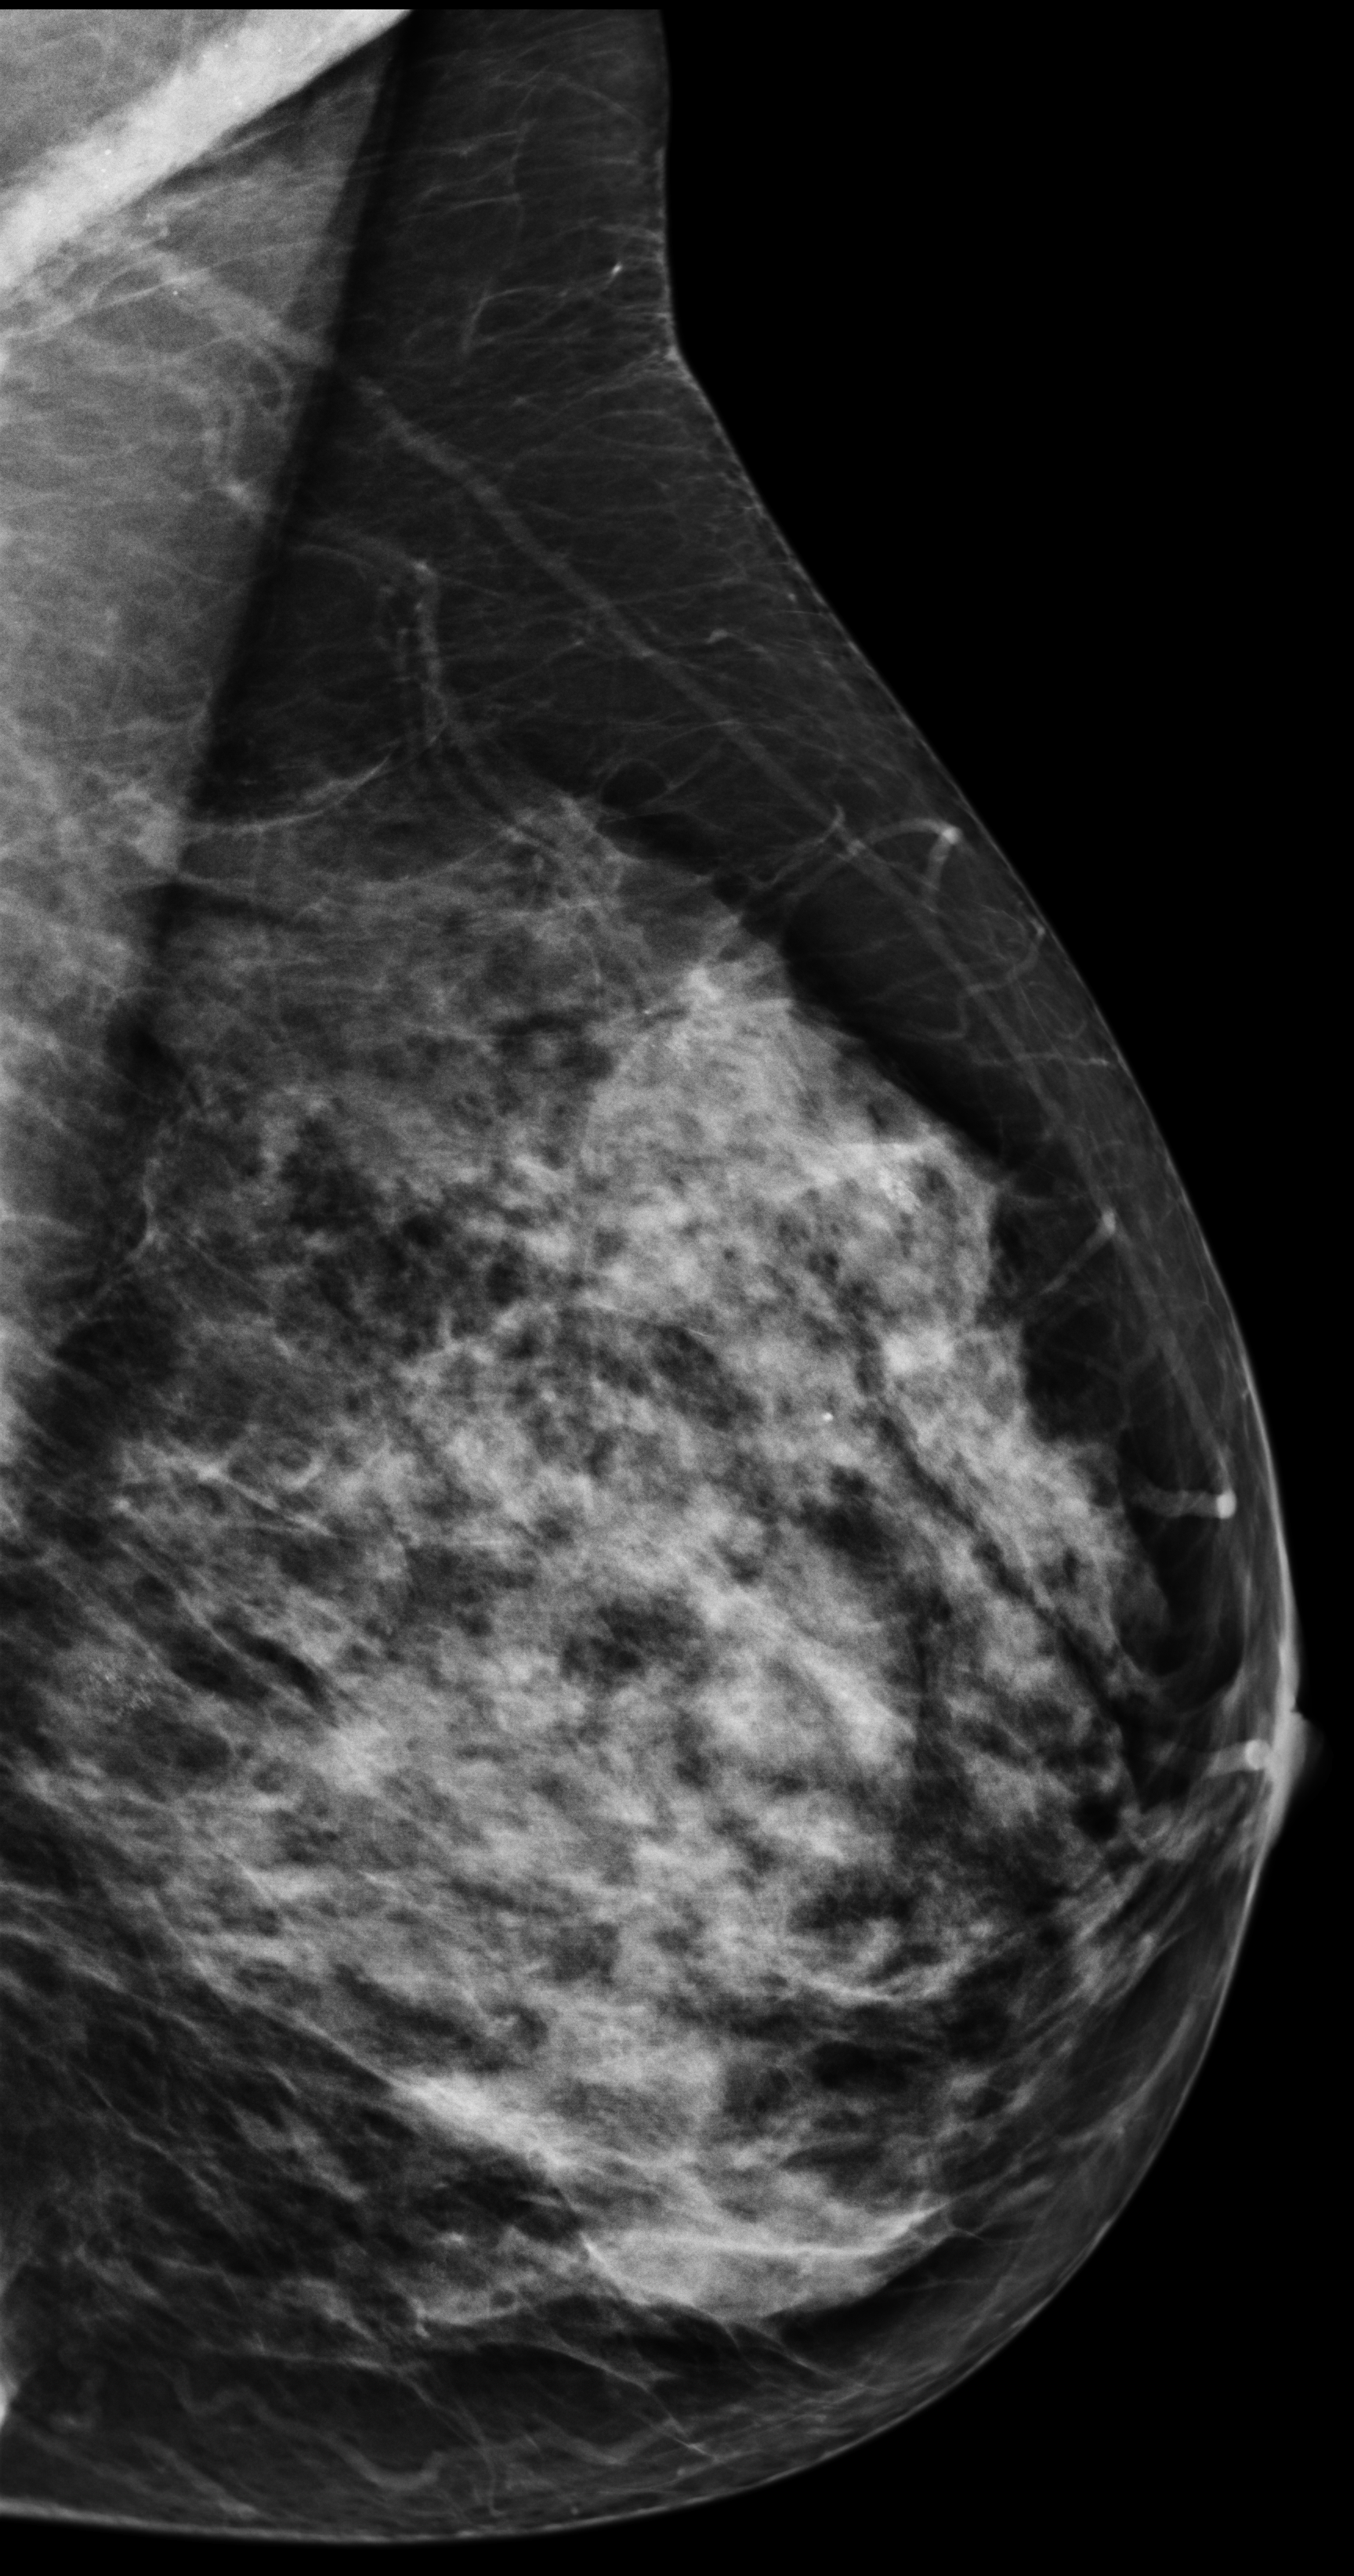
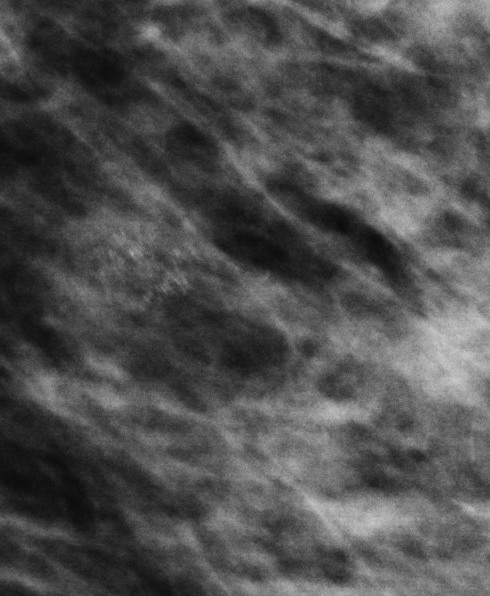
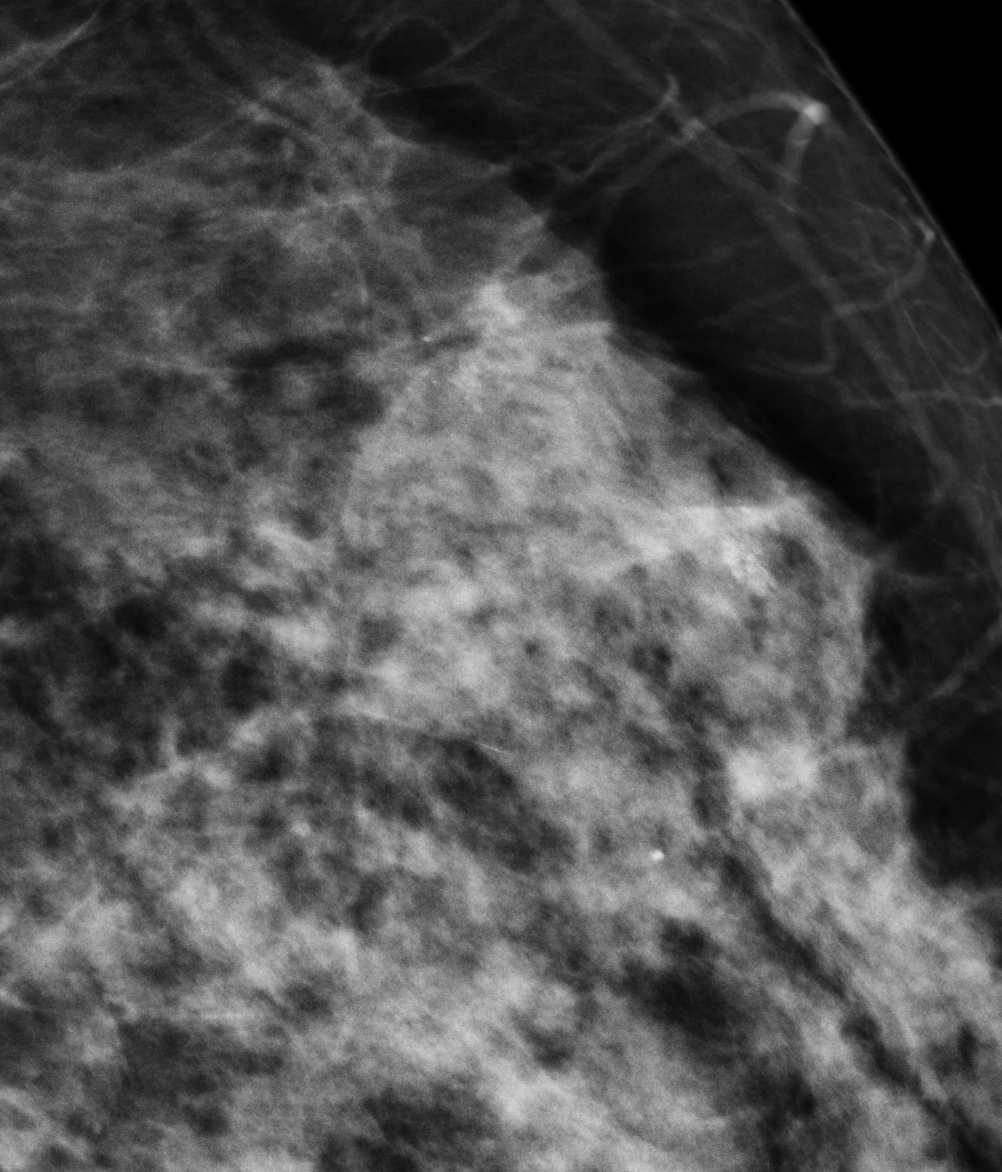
Left MLO mammogram.
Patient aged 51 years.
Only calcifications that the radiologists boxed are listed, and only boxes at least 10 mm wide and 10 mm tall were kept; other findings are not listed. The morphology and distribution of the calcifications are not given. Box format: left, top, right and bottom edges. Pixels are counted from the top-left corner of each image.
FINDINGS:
Microcalcifications are marked in image 1 (two boxes): {"left": 38, "top": 1624, "right": 184, "bottom": 1758} and {"left": 558, "top": 951, "right": 935, "bottom": 1230}.
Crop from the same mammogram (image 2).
Within this crop (image 2) the box around the marked calcifications lies at {"left": 44, "top": 185, "right": 230, "bottom": 356}.
Image 2 contains the first of the boxes listed for image 1.
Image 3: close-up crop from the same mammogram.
Within this crop (image 3) the box around the marked calcifications lies at {"left": 313, "top": 261, "right": 794, "bottom": 617}.
Image 3 contains the second of the boxes listed for image 1.